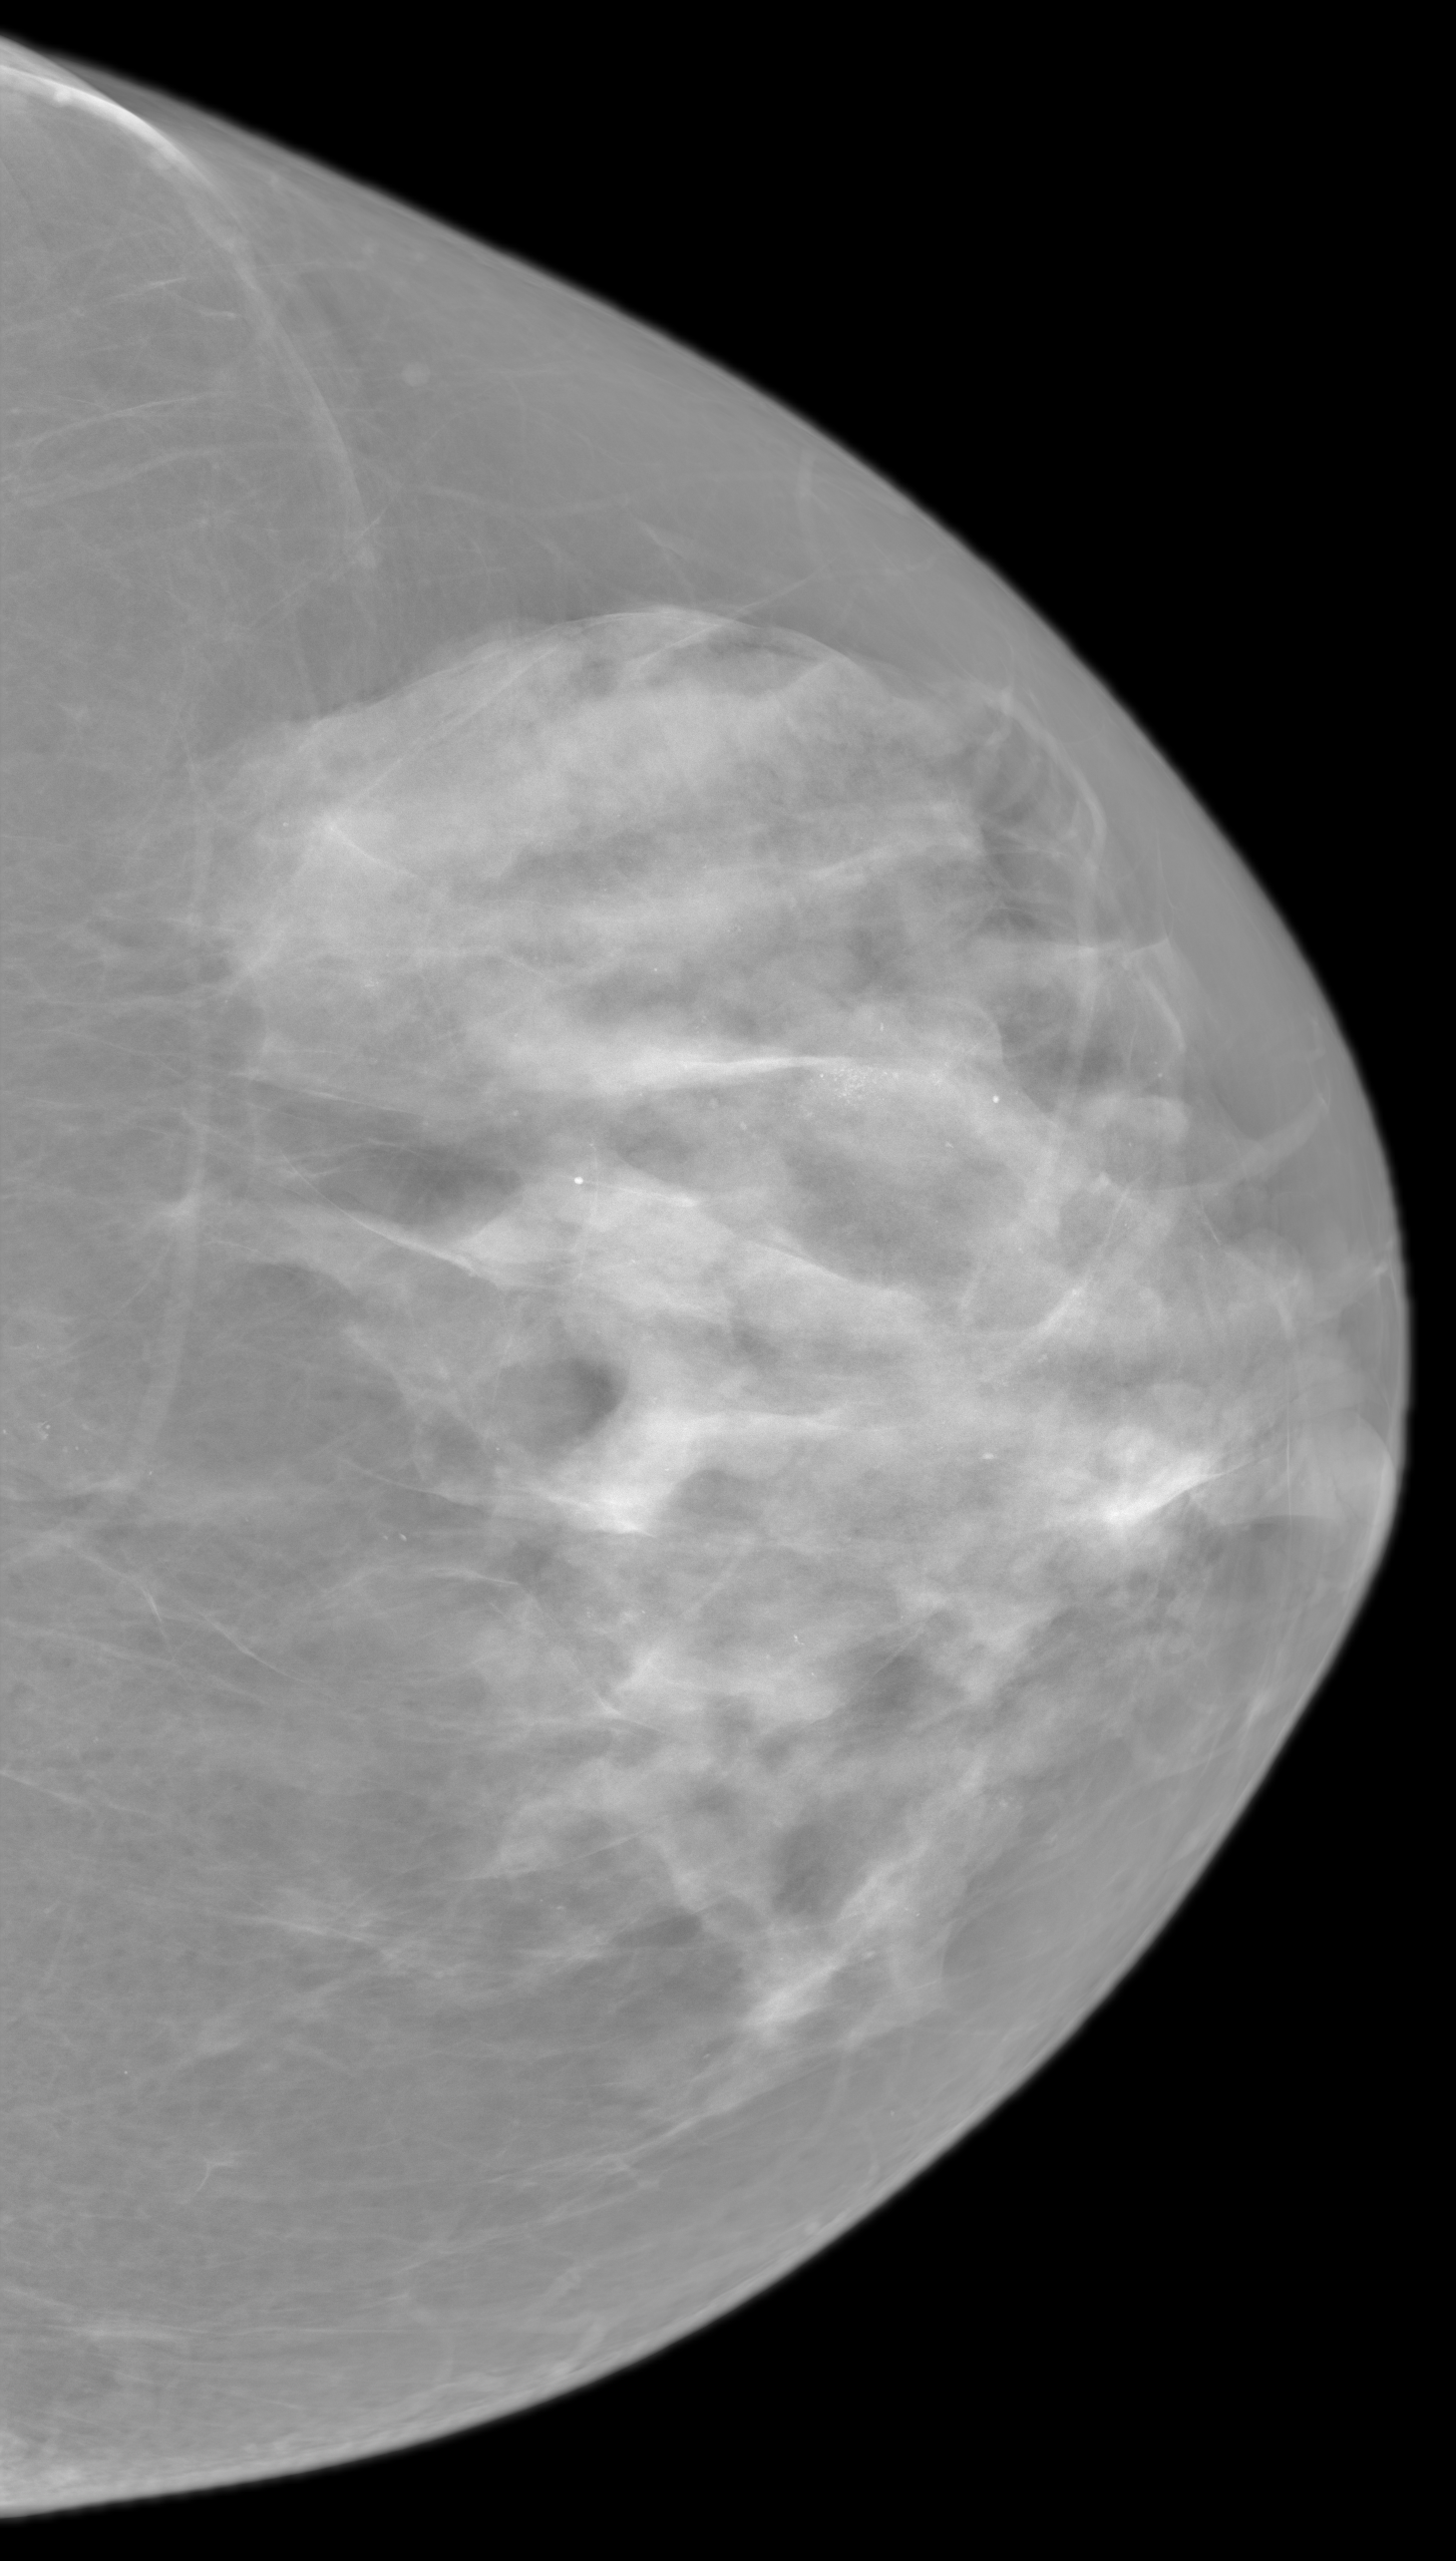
Examination: mammography. Left breast, CC view.
Acquired on a GE unit.
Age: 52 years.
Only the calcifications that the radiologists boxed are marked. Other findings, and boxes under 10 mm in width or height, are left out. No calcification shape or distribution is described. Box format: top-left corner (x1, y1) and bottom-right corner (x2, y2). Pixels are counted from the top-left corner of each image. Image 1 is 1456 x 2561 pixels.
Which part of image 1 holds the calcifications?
The radiologists marked microcalcifications in image 1: (x1=774, y1=1009, x2=929, y2=1141).
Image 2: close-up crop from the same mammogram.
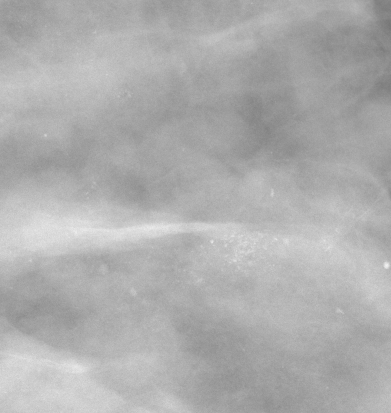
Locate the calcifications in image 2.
Marked in image 2: microcalcifications, at (x1=164, y1=175, x2=320, y2=307).